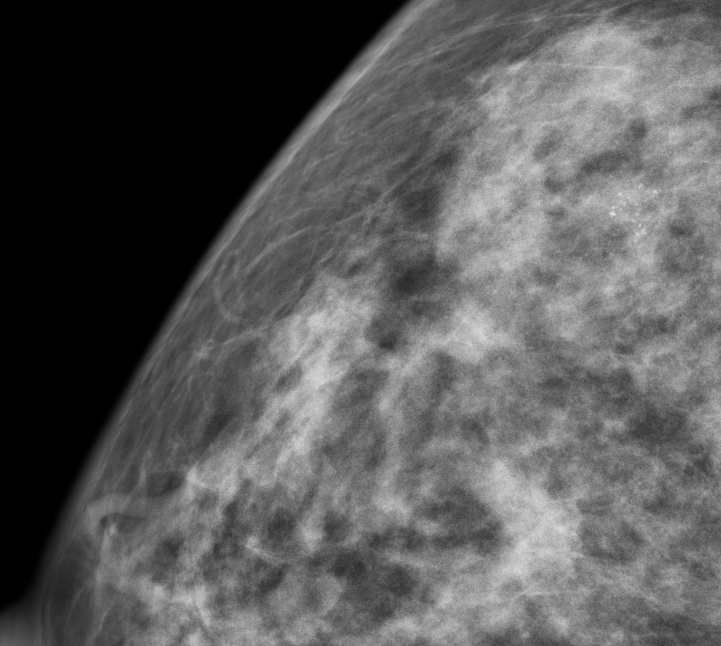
Cropped detail of a digital mammogram.
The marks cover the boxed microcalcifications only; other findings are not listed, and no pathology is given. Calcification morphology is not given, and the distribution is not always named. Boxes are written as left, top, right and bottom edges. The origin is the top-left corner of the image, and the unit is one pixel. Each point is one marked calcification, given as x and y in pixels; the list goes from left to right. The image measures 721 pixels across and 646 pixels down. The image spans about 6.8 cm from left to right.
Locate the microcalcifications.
The radiologists marked a cluster of microcalcifications: (left=581, top=160, right=684, bottom=258).
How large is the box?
The box measures about 10 x 9 mm (width x height).
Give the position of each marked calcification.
The radiologists marked 9 calcifications individually, at (x=612, y=213), (x=613, y=207), (x=620, y=194), (x=636, y=214), (x=637, y=234), (x=639, y=225), (x=640, y=186), (x=643, y=231), (x=655, y=191).